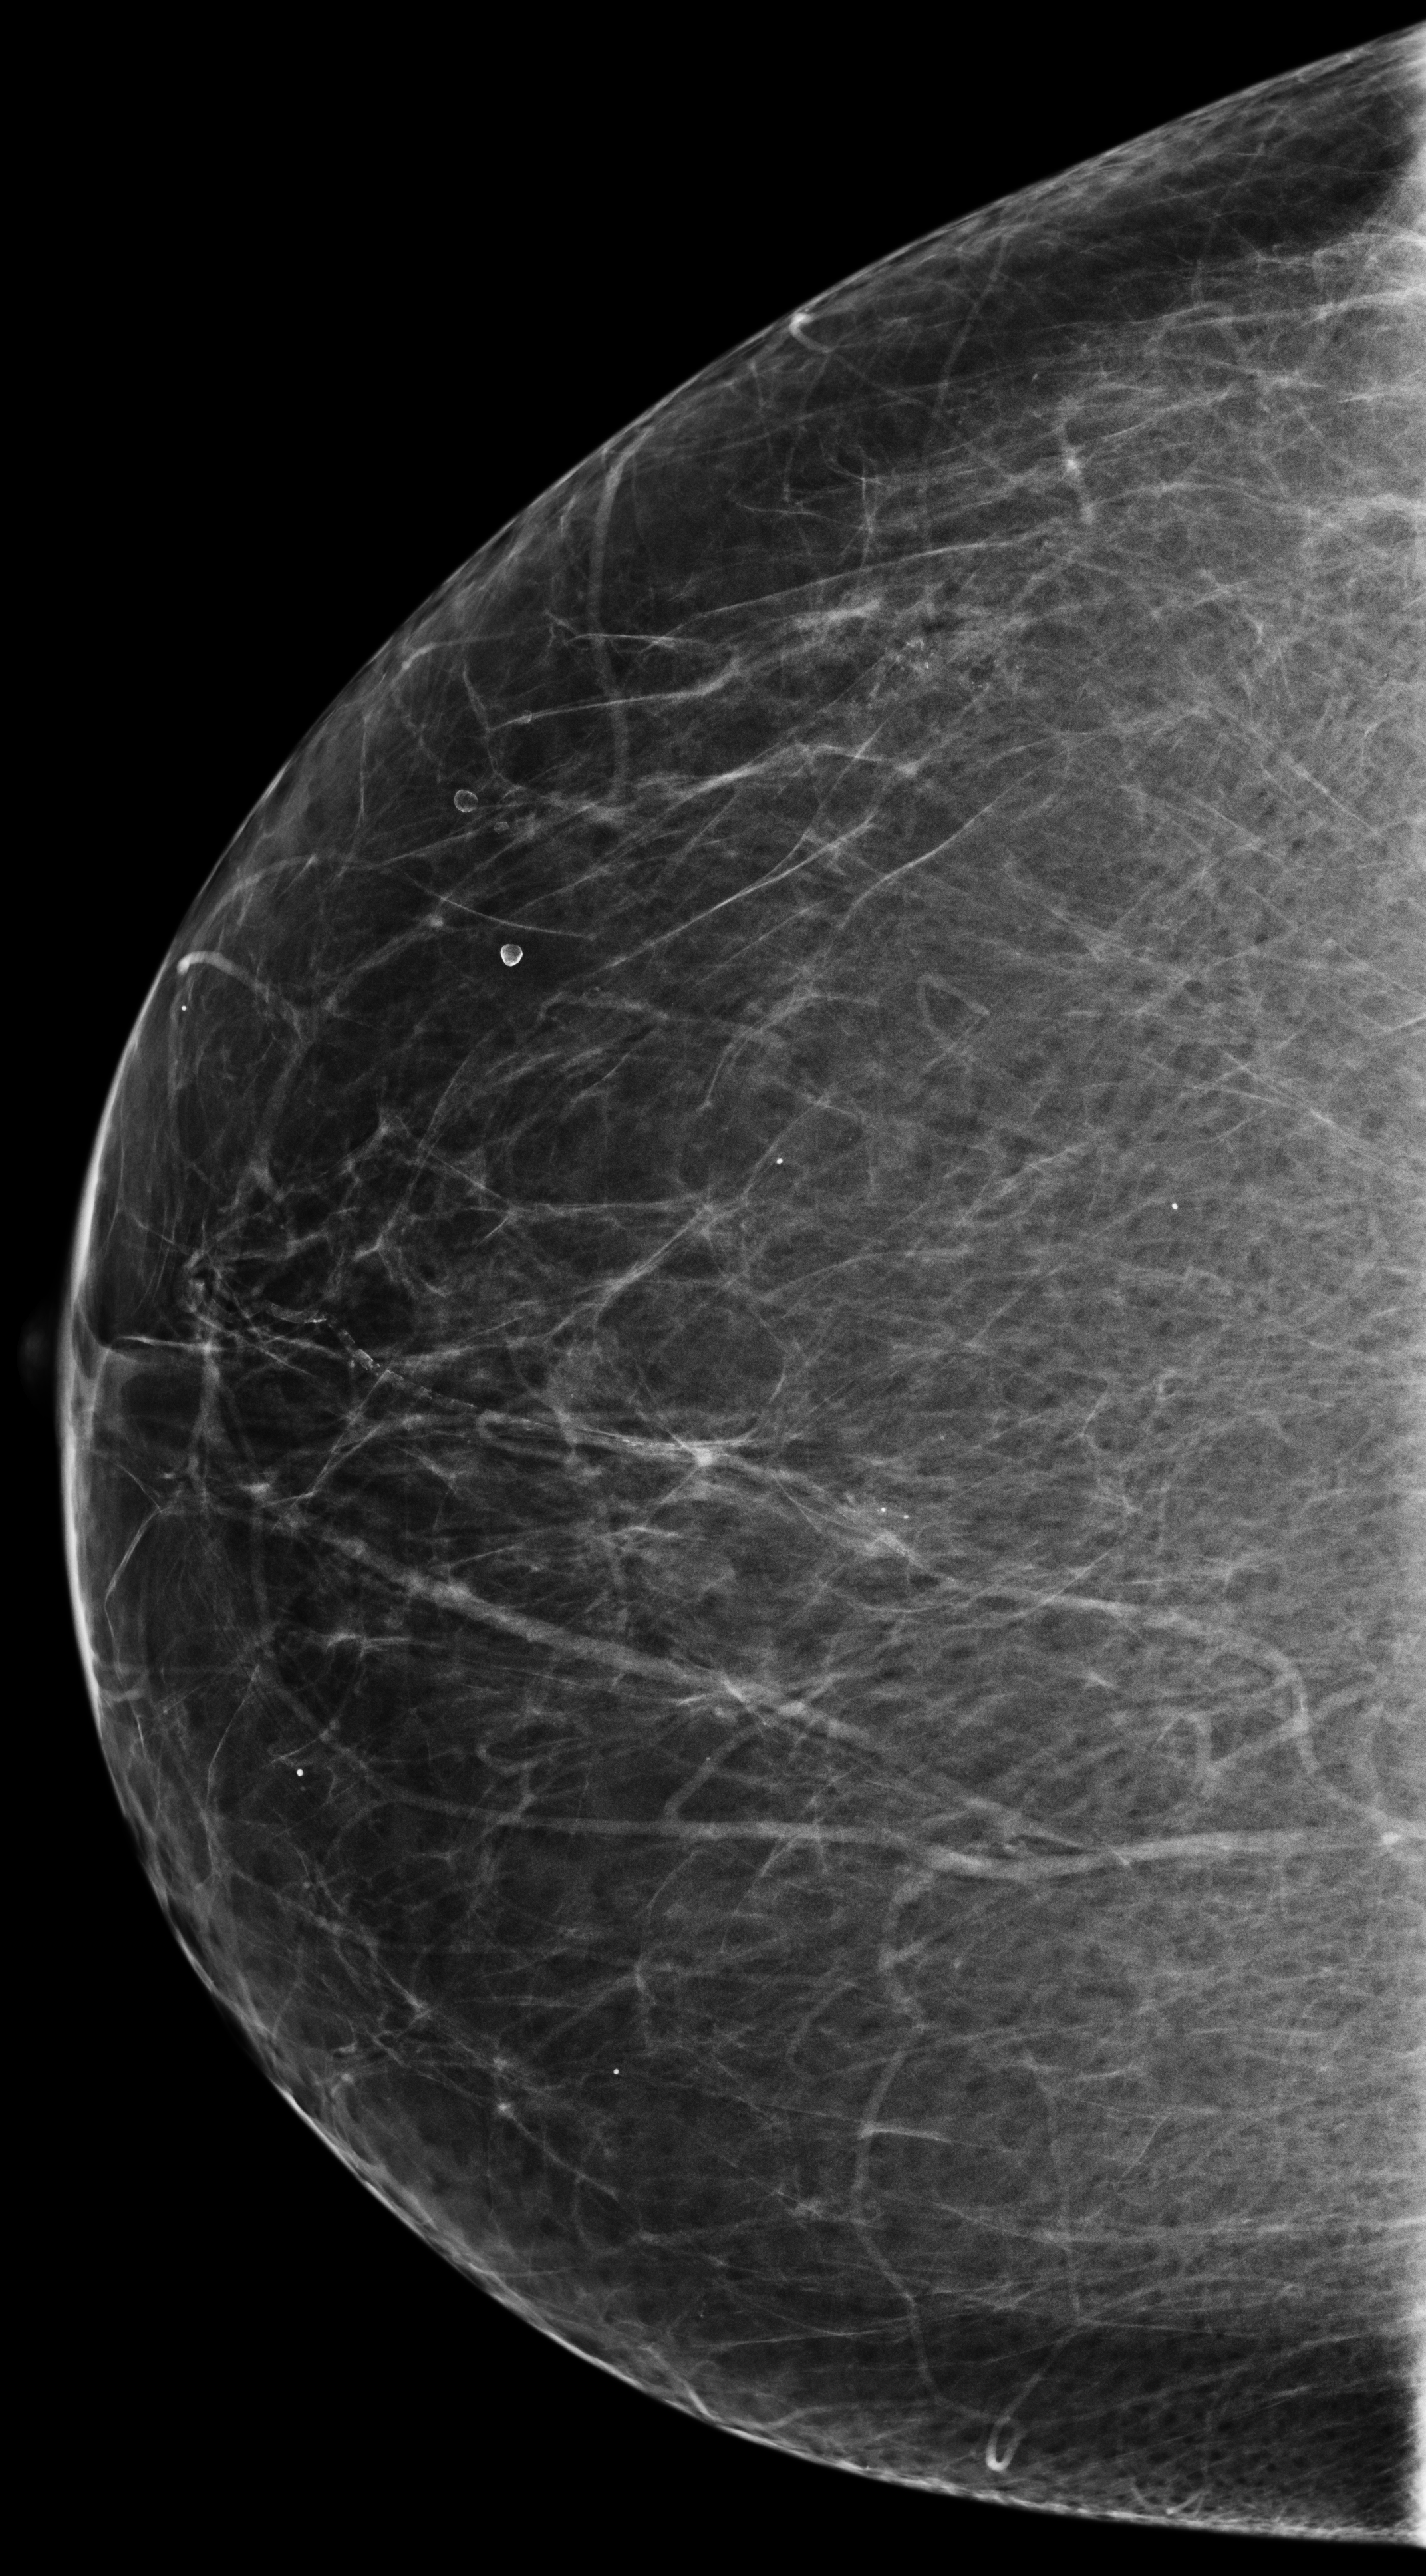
CC view, right breast, digital mammogram.
The image comes from a Hologic system.
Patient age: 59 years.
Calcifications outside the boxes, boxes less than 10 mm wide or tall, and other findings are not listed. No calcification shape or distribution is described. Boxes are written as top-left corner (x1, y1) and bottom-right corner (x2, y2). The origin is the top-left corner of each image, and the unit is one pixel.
{"image": 1, "finding": "microcalcifications", "boxes": [{"x1": 802, "y1": 615, "x2": 1057, "y2": 715}]}
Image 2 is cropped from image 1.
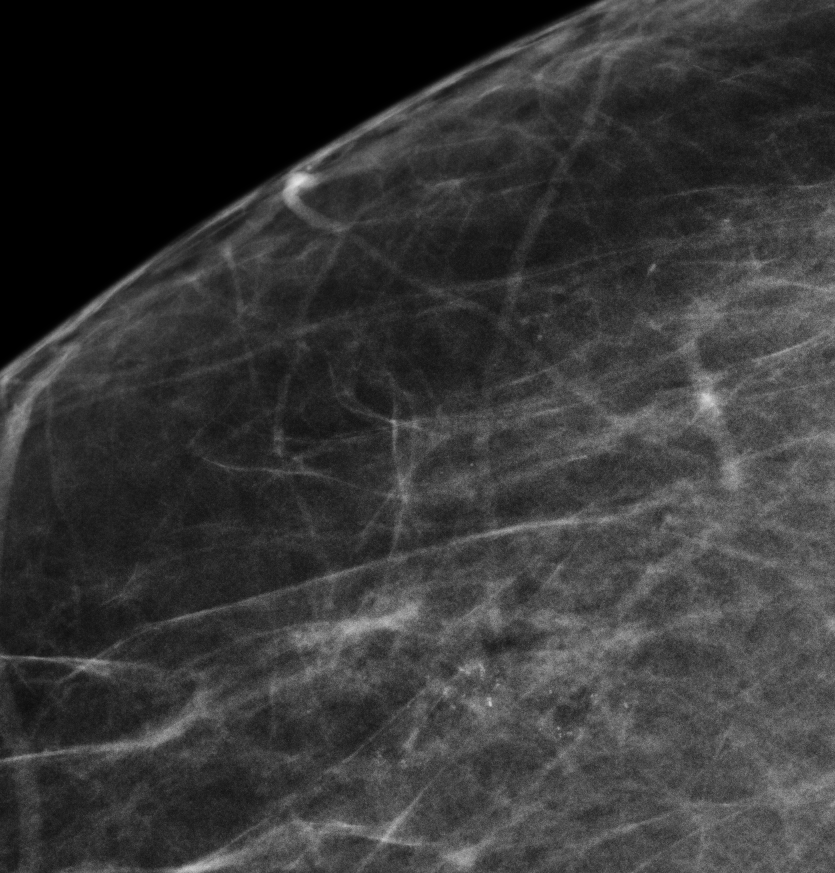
{"image": 2, "finding": "microcalcifications", "boxes": [{"x1": 302, "y1": 627, "x2": 685, "y2": 777}]}